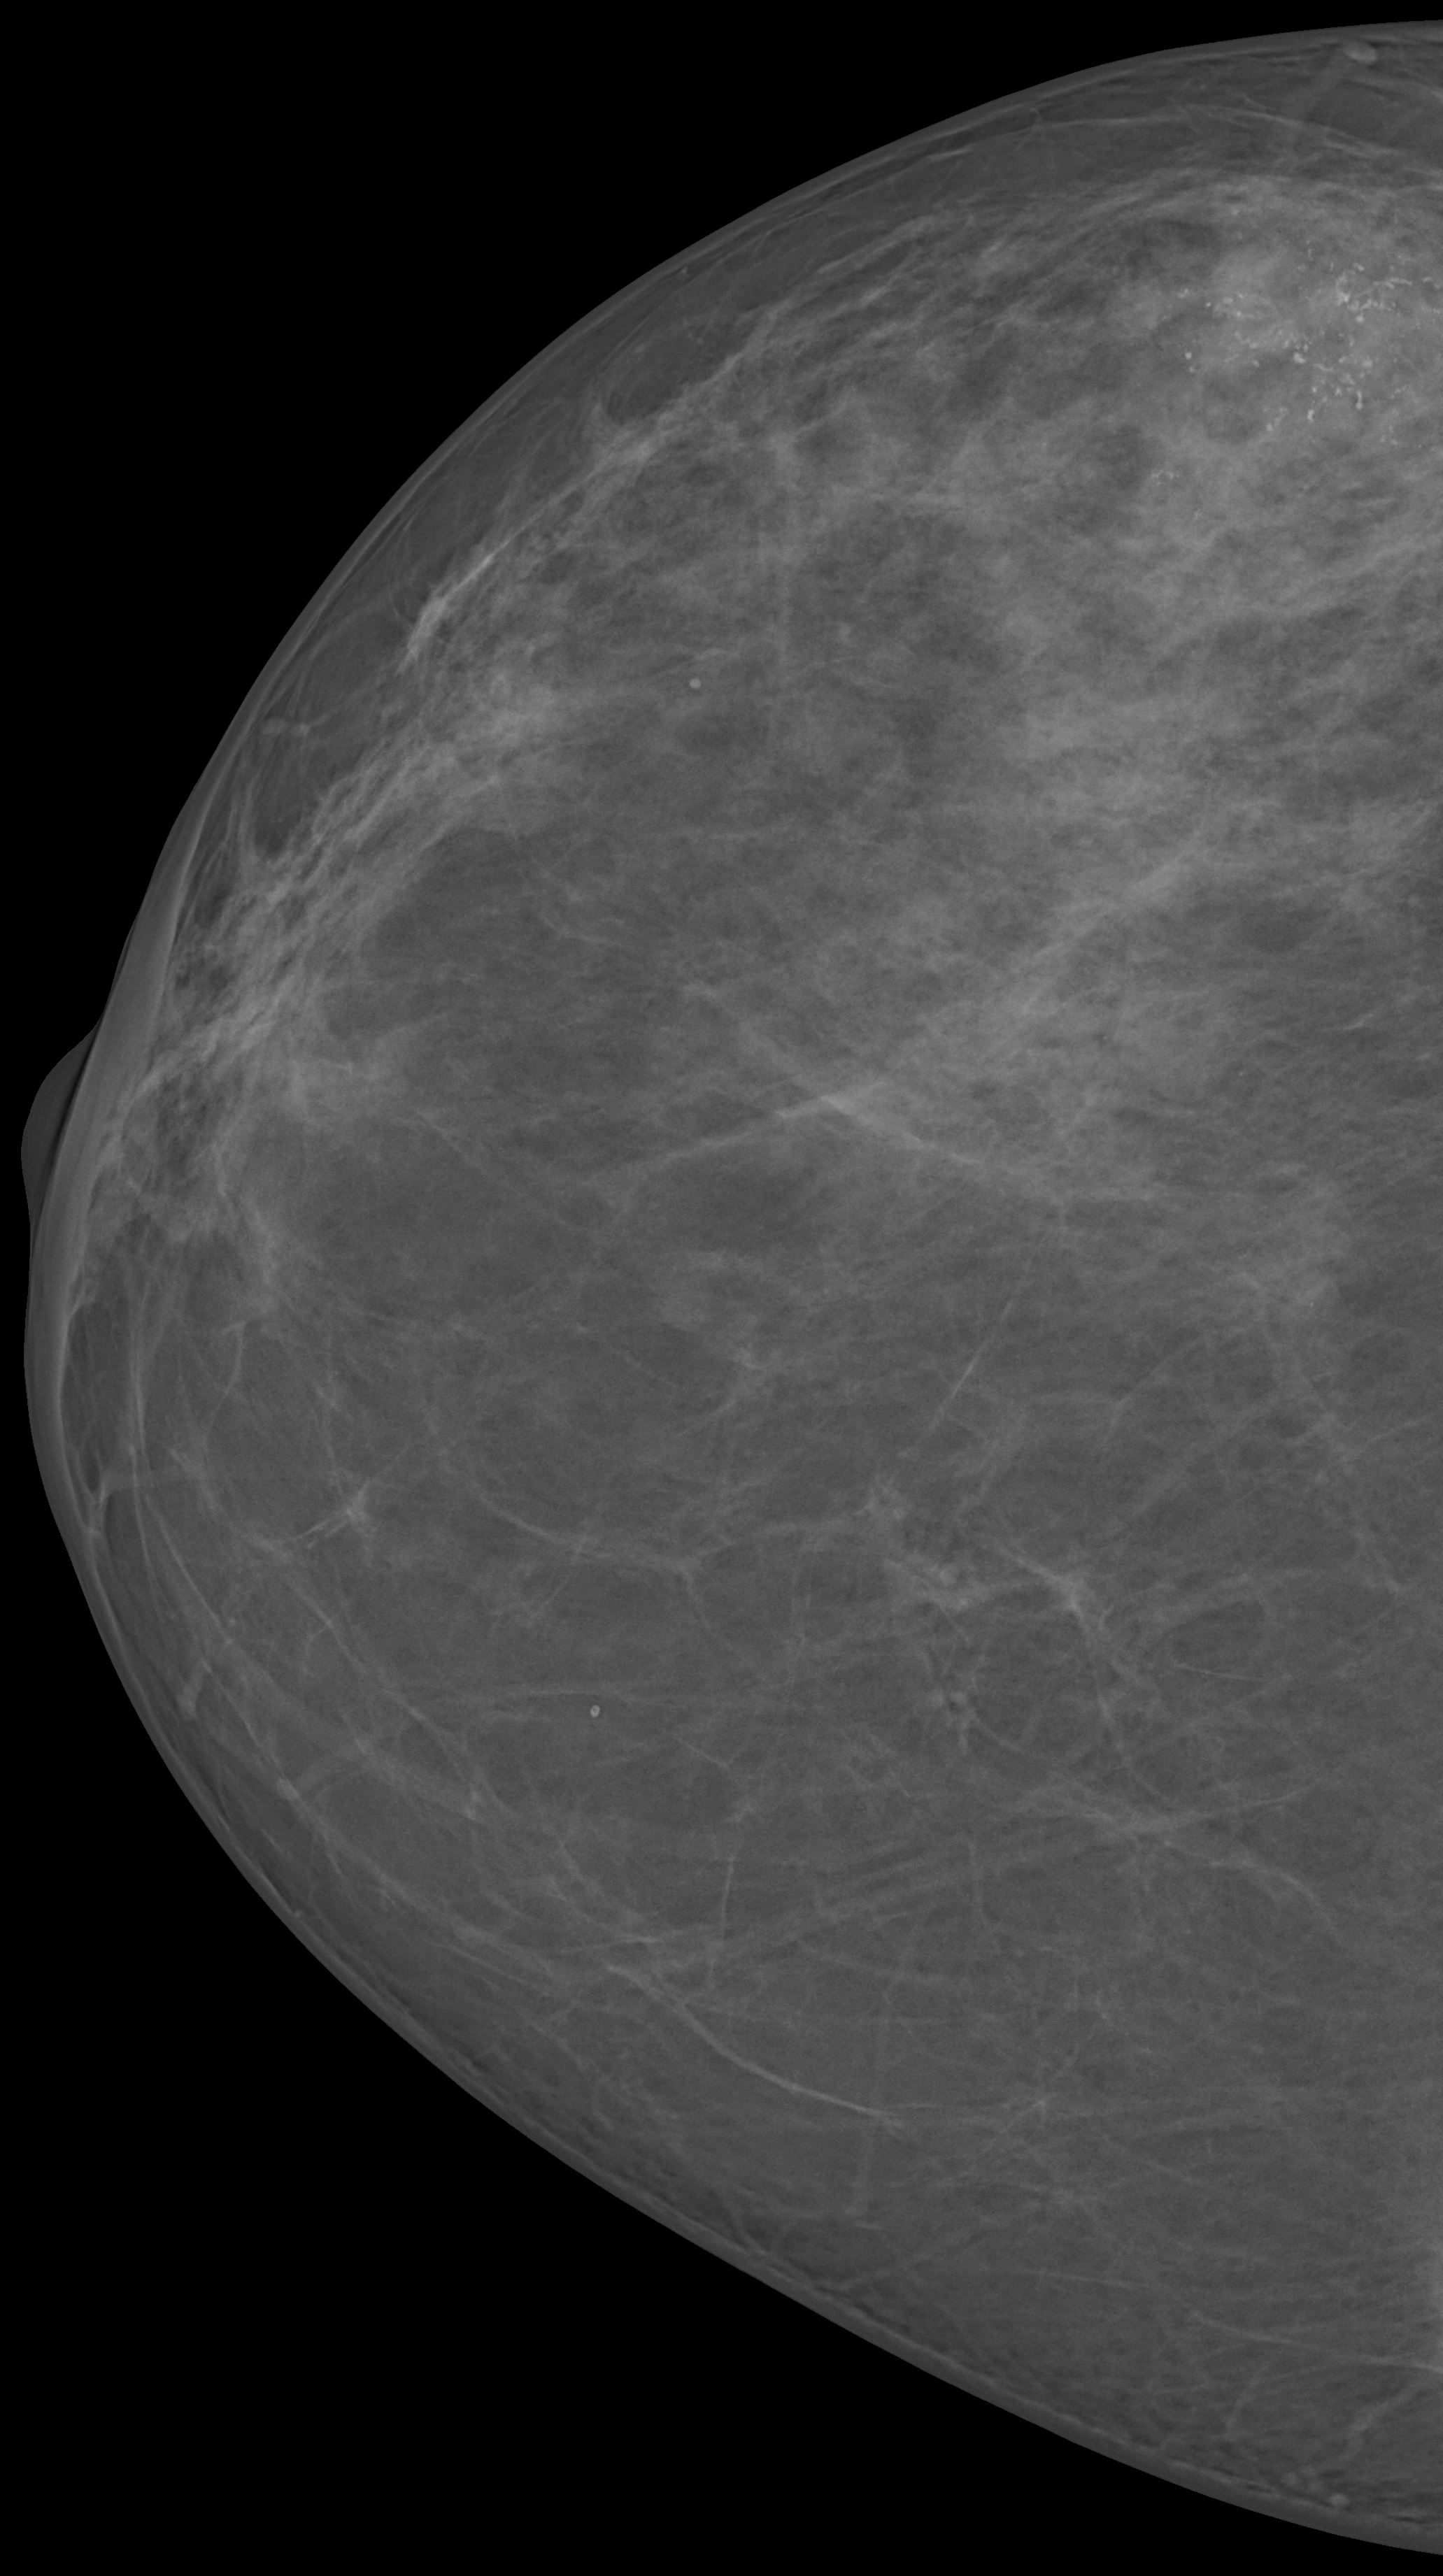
Examination: mammography. Right breast, craniocaudal view.
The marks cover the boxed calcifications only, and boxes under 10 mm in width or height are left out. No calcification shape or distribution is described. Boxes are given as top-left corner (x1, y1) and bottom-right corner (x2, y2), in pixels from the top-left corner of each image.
Marked in image 1: calcifications, at (x1=1141, y1=186, x2=1443, y2=496).
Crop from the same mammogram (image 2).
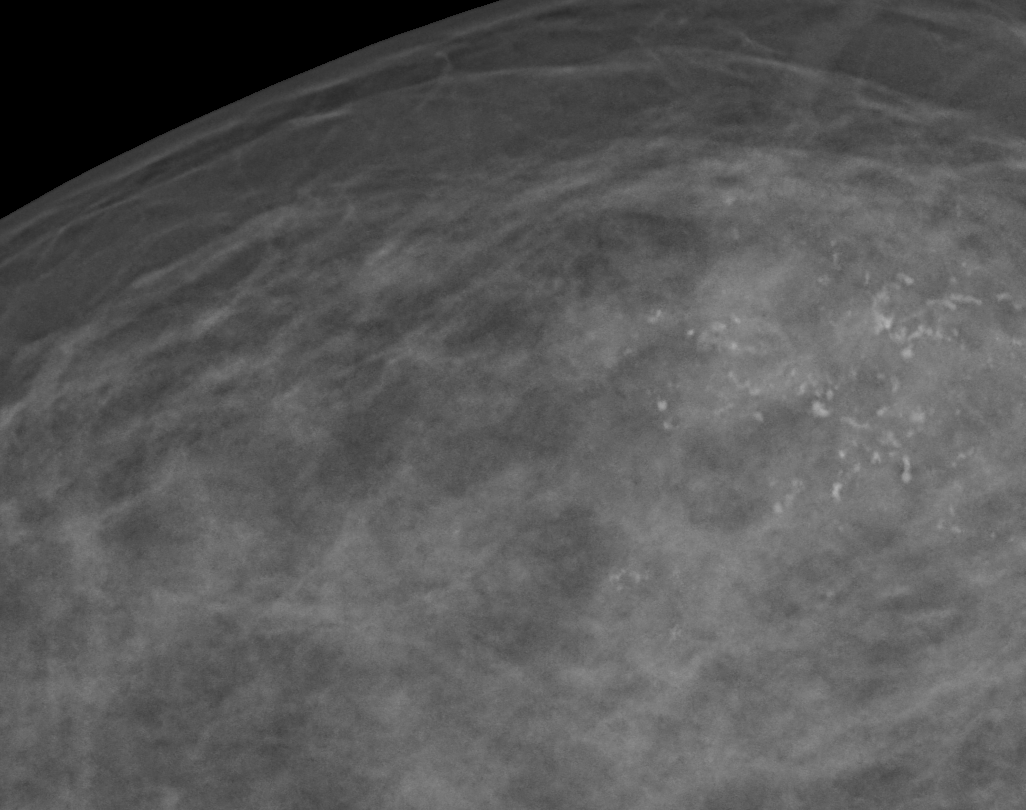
The radiologists marked calcifications in image 2: (x1=594, y1=163, x2=1026, y2=607).